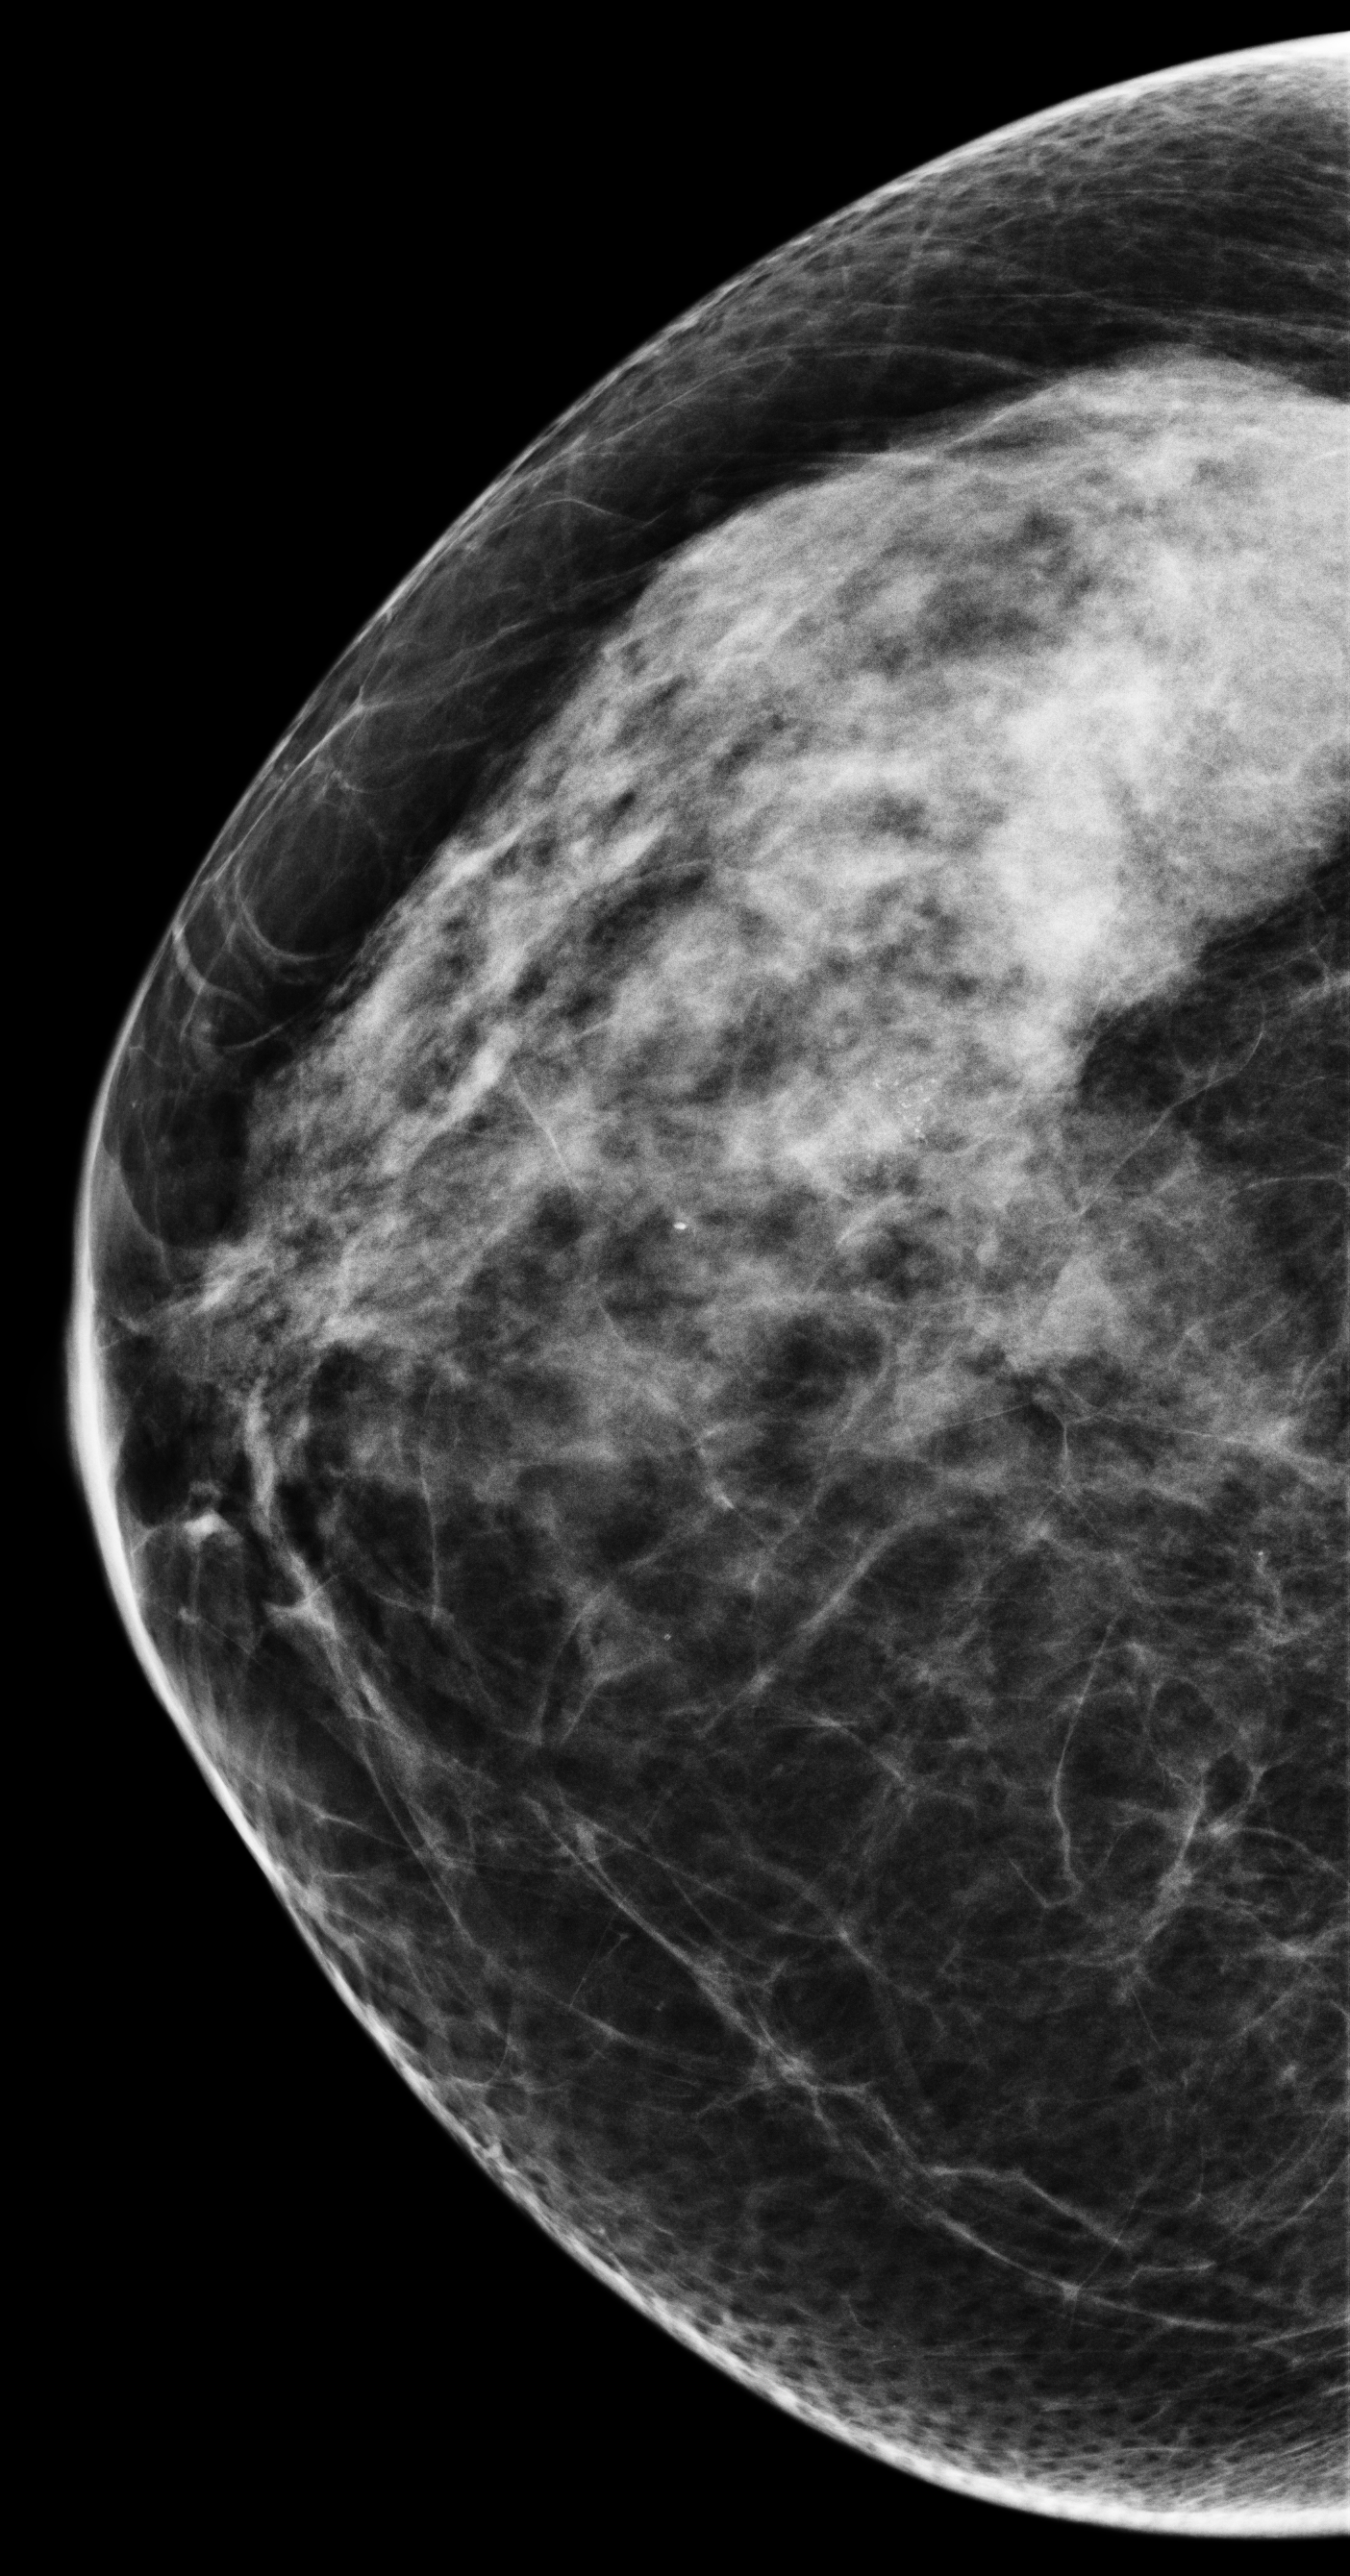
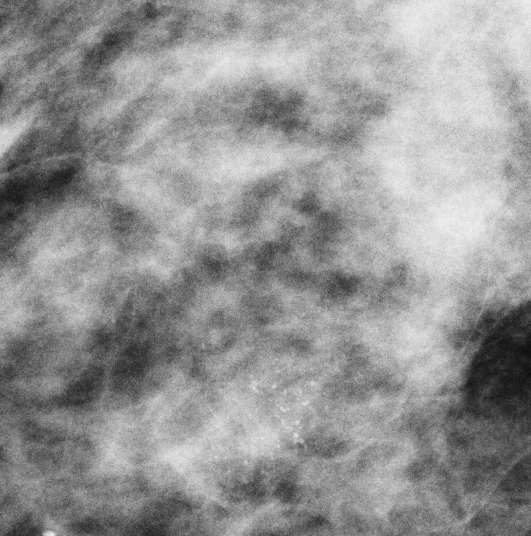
Examination: mammography. Right breast, craniocaudal (CC) view.
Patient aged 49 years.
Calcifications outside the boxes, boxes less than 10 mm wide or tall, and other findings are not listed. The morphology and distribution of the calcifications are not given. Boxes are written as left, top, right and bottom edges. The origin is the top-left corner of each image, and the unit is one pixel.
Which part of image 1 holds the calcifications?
The radiologists marked calcifications in image 1: {"left": 807, "top": 1048, "right": 979, "bottom": 1197}.
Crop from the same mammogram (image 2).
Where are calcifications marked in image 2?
In image 2, the box around the marked calcifications lies at {"left": 181, "top": 349, "right": 360, "bottom": 504}.